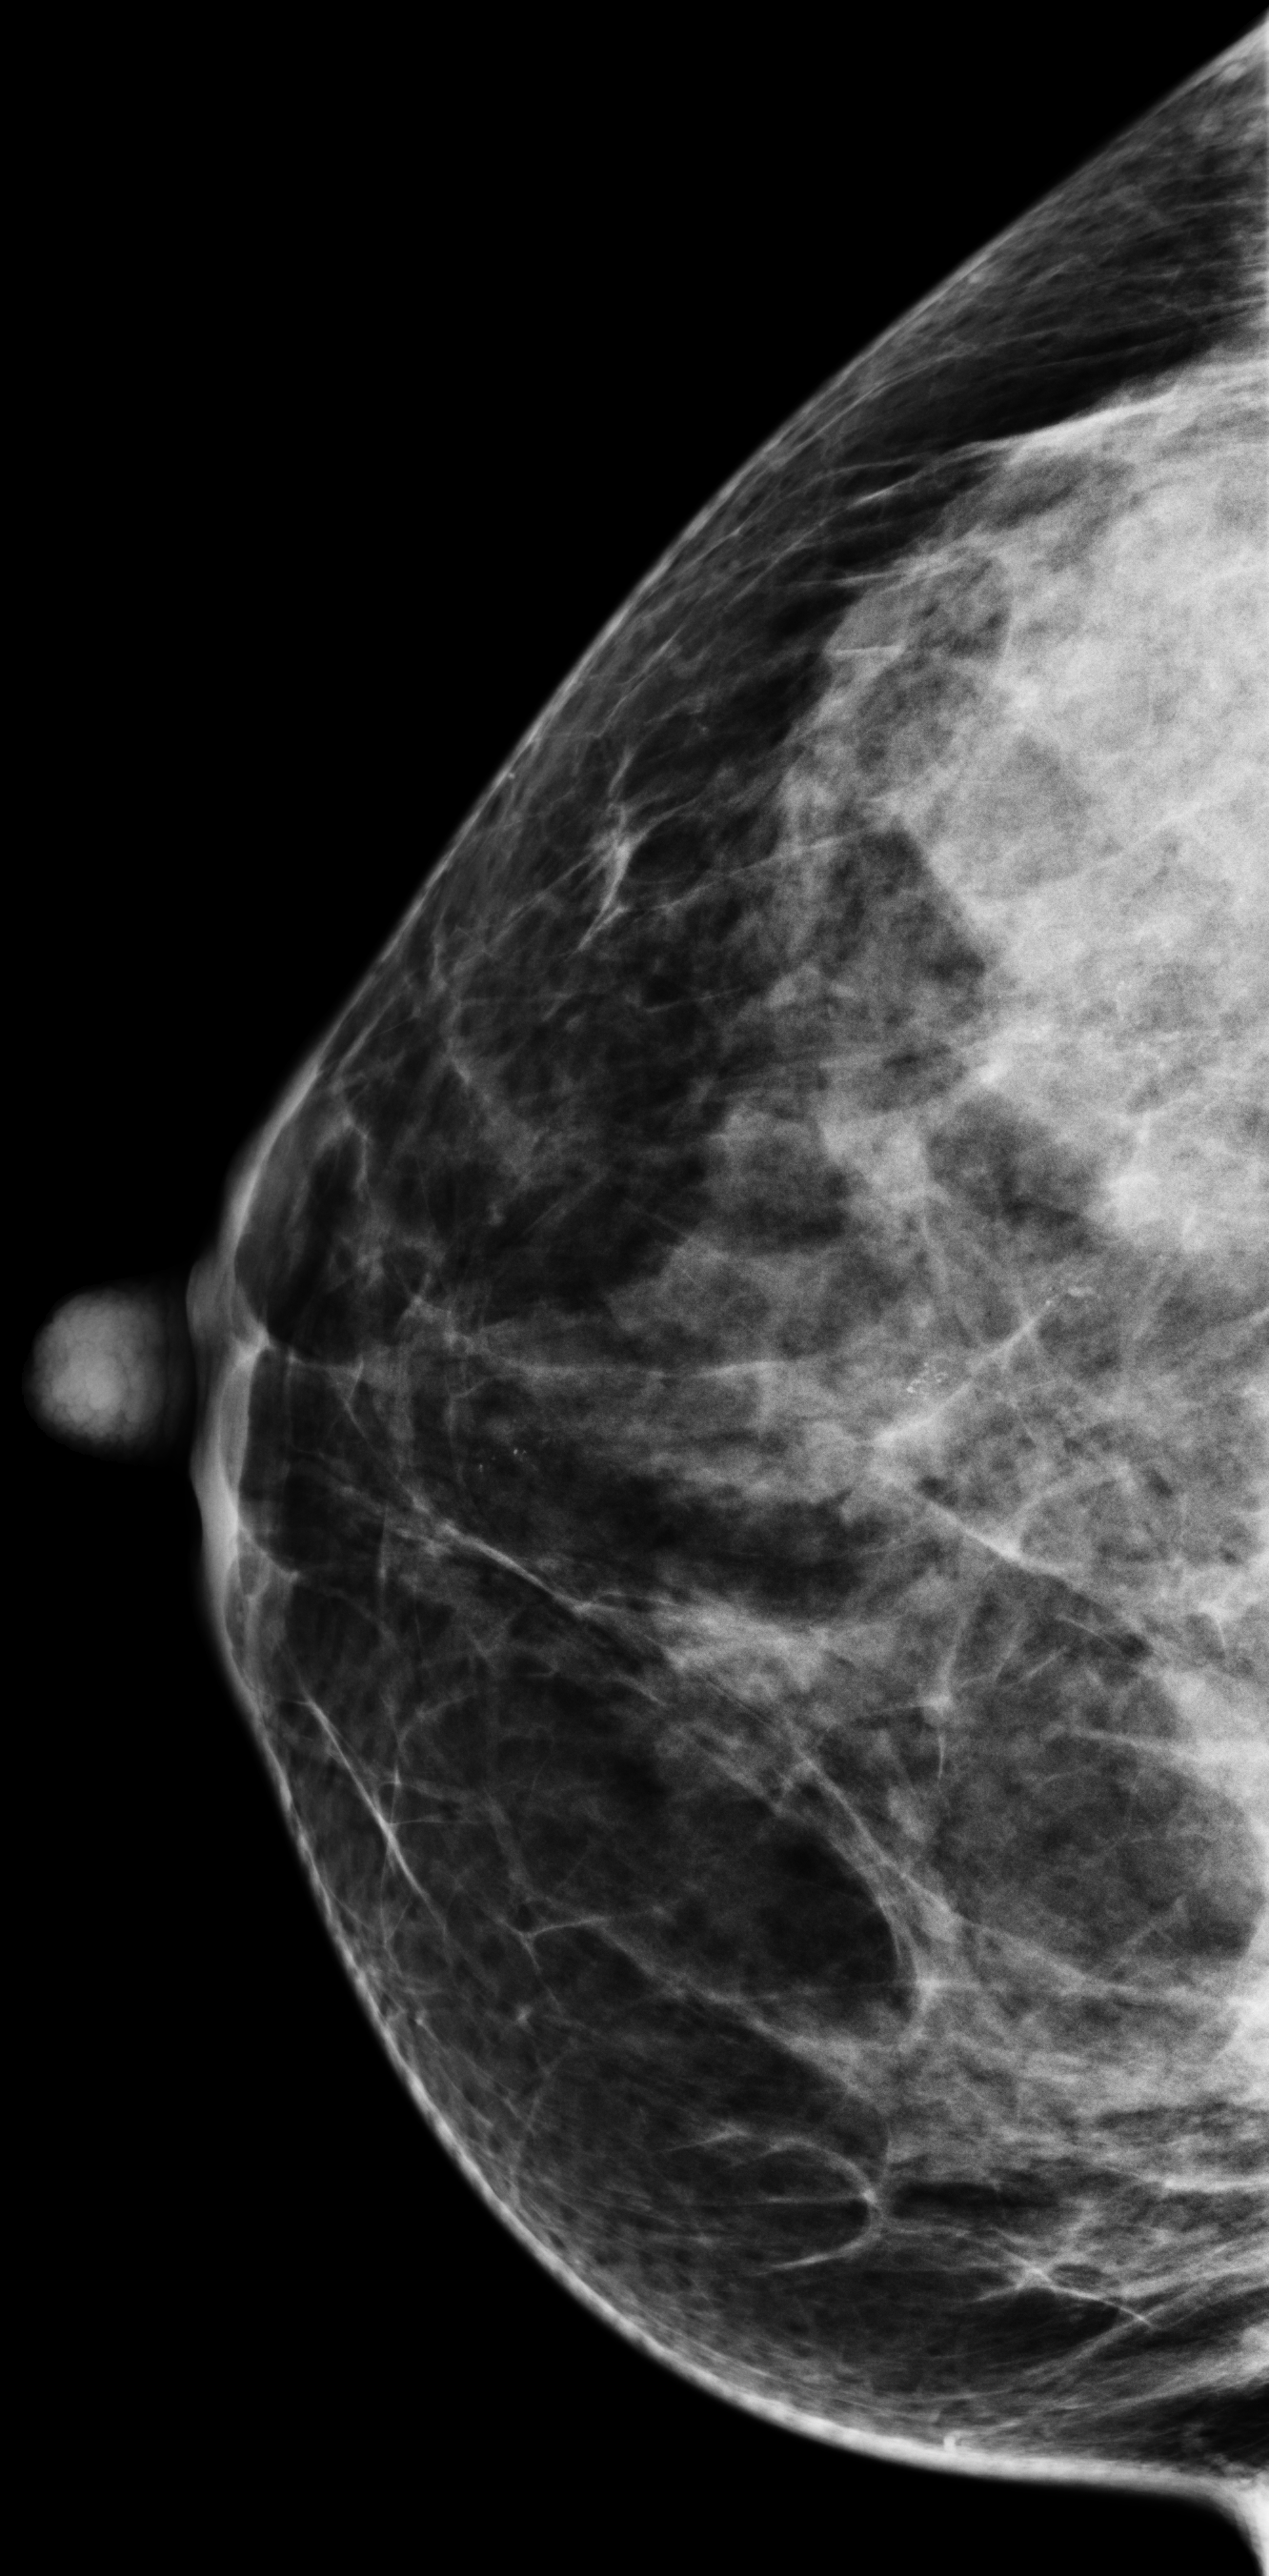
Mammogram of the right breast, craniocaudal (CC) view.
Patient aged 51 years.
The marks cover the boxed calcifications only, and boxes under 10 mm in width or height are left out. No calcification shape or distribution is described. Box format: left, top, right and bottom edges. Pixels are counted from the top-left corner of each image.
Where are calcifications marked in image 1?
Marked in image 1: microcalcifications, at (left=1028, top=904, right=1184, bottom=1117).
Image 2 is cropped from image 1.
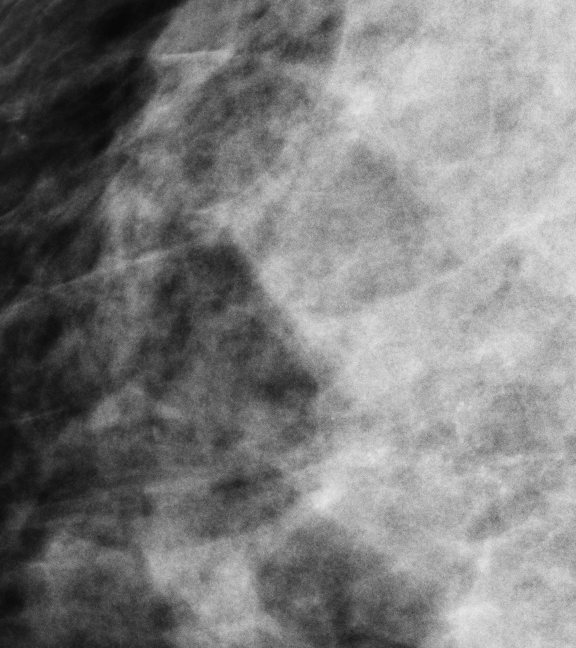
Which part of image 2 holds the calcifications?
The marked calcifications lie within (left=363, top=321, right=527, bottom=544) in image 2.